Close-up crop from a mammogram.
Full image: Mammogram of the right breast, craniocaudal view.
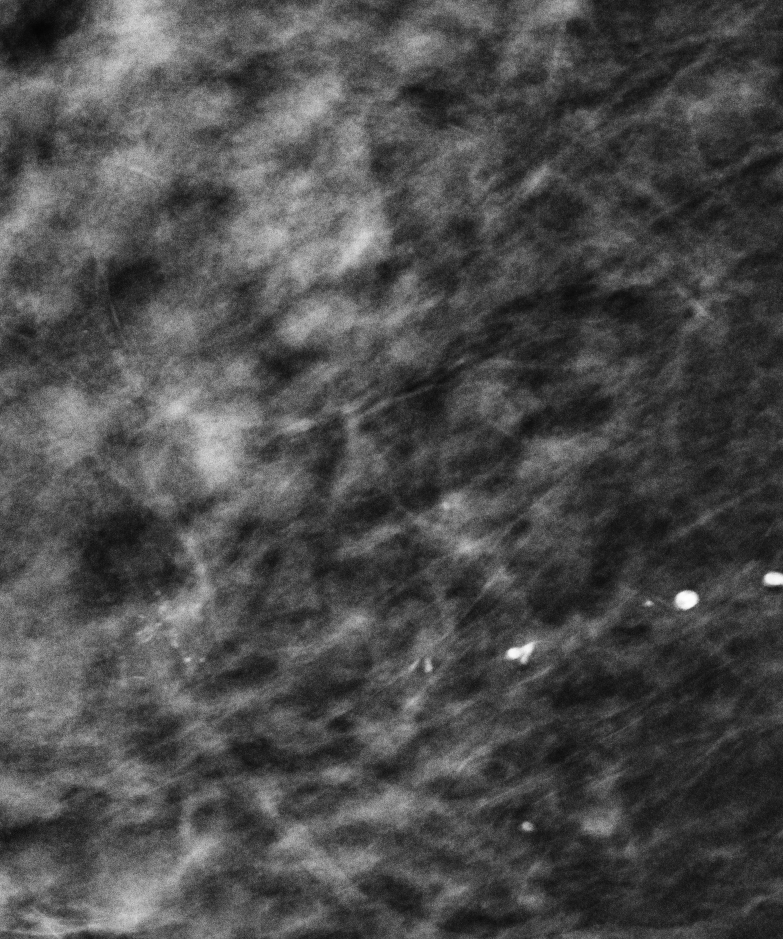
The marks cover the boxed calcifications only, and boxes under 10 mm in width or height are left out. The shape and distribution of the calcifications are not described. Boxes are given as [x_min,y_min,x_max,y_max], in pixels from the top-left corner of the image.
The radiologists marked calcifications: [29,547,251,755] and [359,435,576,621].